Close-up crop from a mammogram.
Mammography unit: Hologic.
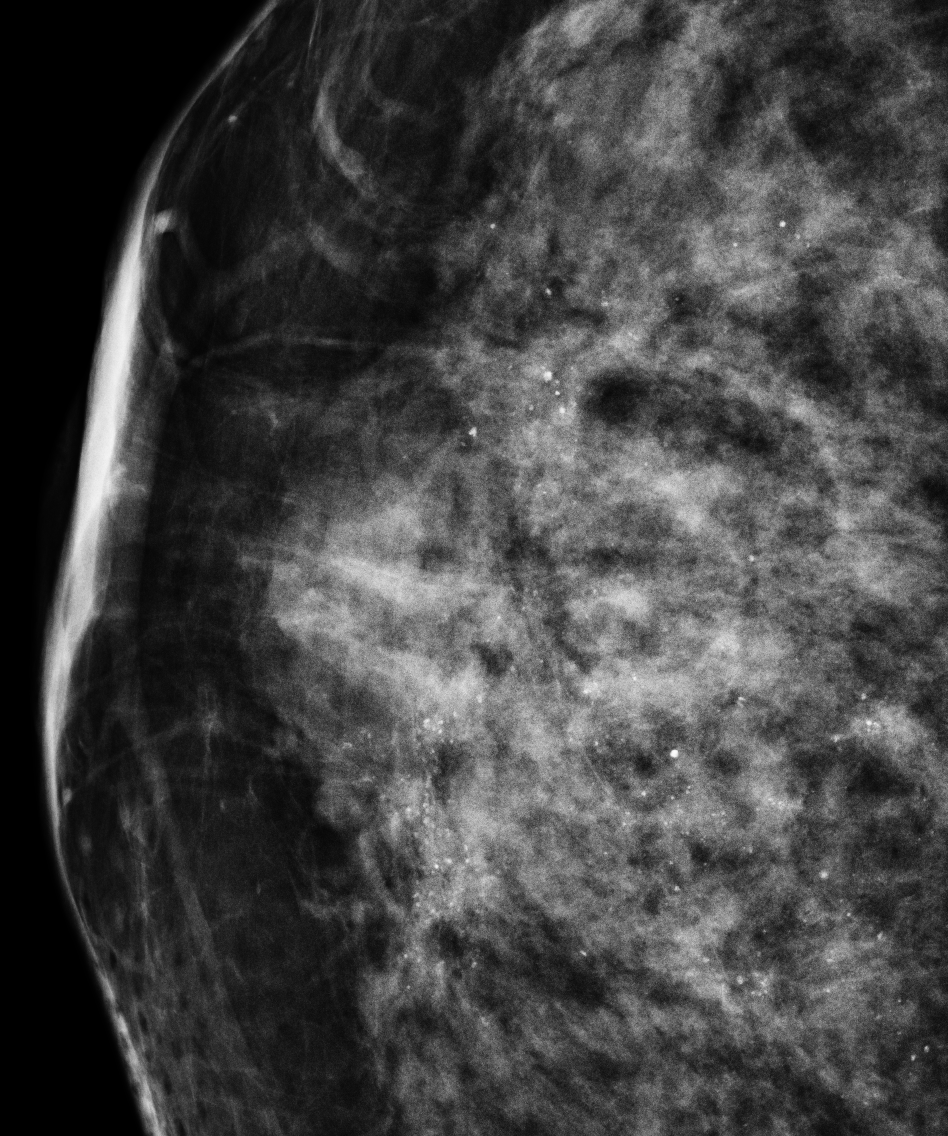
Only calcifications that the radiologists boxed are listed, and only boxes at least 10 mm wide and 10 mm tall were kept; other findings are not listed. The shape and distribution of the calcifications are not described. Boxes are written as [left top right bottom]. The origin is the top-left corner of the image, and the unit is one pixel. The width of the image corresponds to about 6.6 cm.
Marked microcalcifications: [345 626 590 1044]
Box size (width x height): about 17 x 29 mm